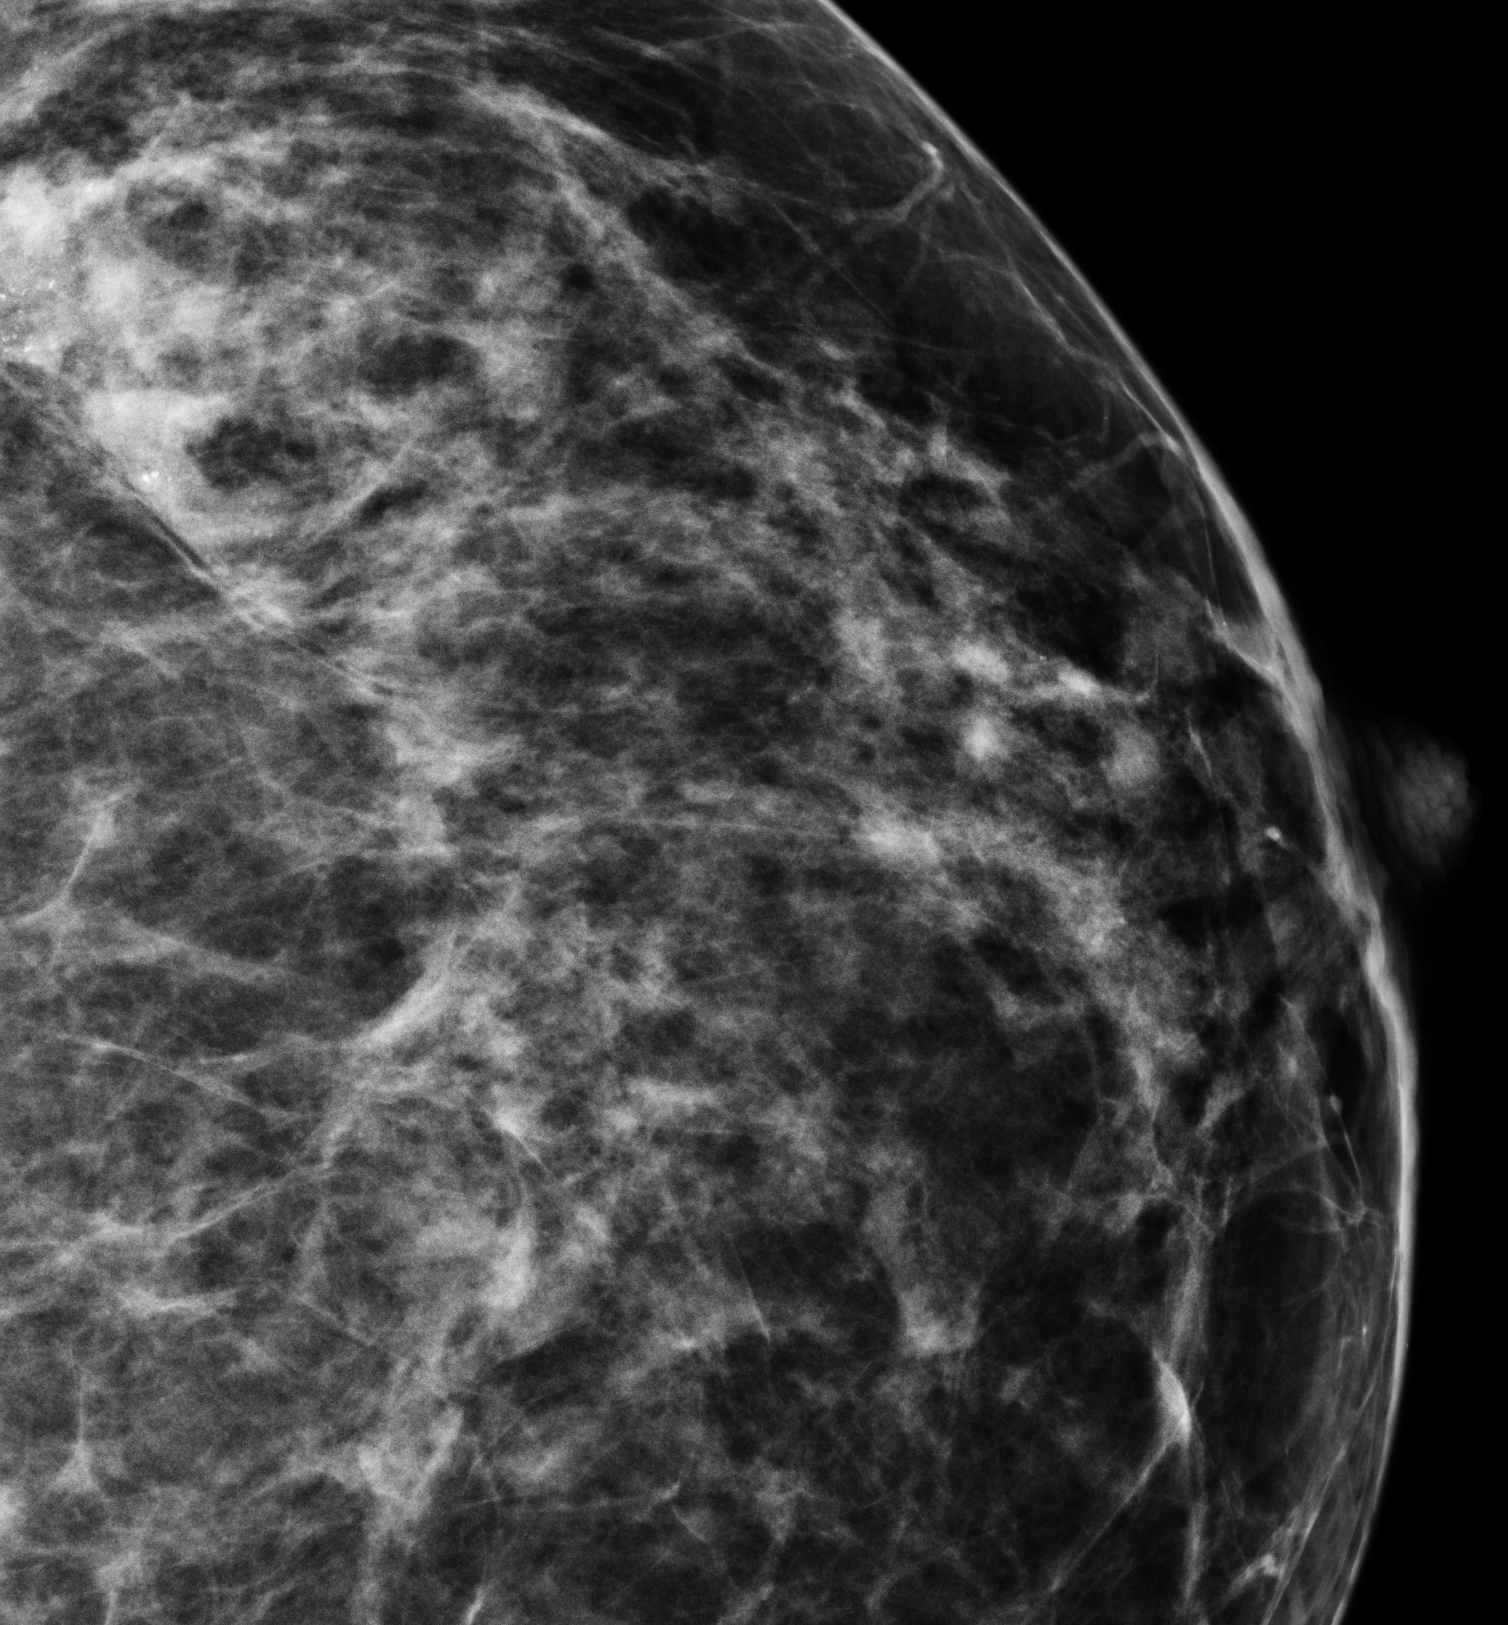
Part of a mammogram, cropped from the full view.
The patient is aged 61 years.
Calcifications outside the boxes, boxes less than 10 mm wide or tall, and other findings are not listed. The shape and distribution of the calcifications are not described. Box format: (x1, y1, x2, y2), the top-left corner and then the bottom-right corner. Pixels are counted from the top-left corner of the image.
Marked calcifications: (12, 133, 357, 587)